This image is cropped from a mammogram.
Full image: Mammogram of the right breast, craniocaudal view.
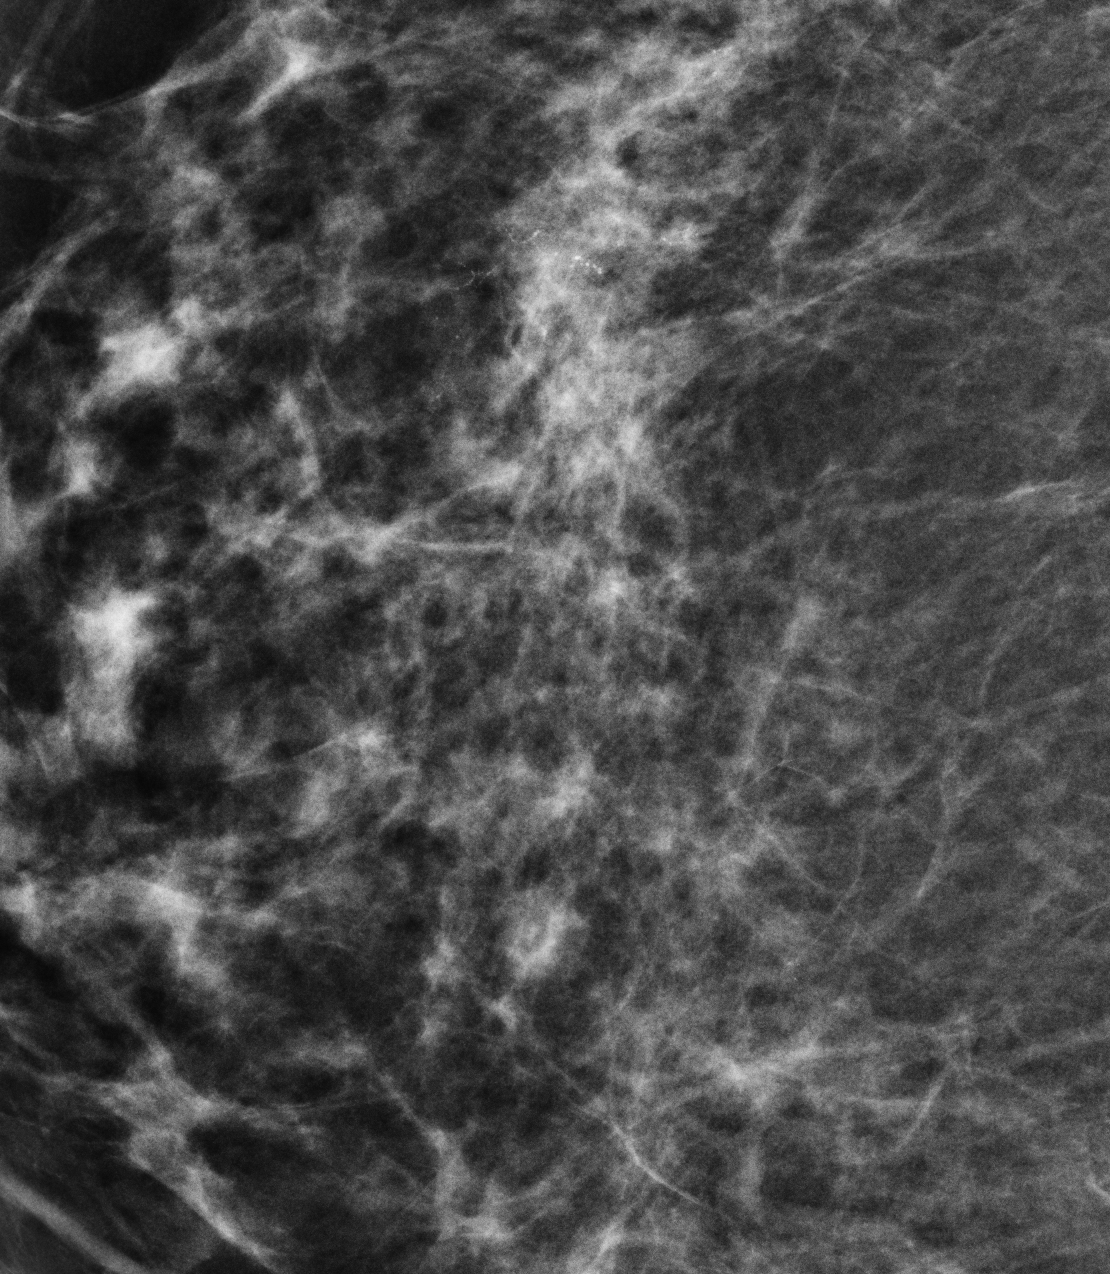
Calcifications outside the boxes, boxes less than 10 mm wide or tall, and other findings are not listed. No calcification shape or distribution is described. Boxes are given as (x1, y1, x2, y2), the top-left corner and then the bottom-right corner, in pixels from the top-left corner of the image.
The radiologists marked microcalcifications: (408, 222, 719, 495).